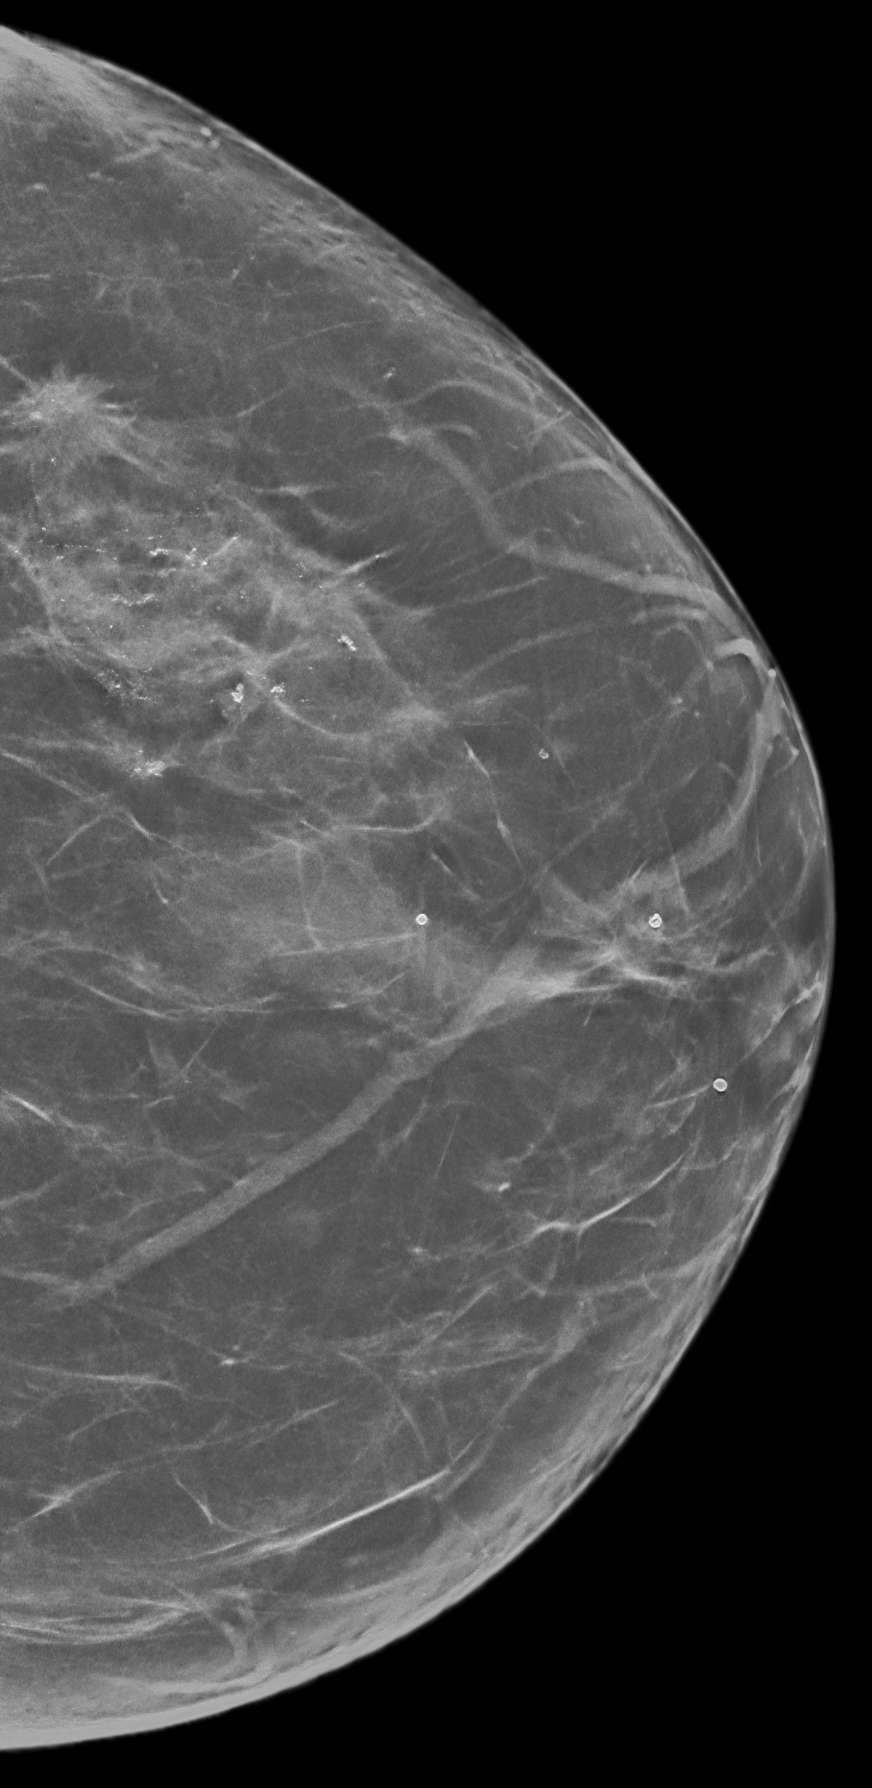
Craniocaudal view, left breast, digital mammogram.
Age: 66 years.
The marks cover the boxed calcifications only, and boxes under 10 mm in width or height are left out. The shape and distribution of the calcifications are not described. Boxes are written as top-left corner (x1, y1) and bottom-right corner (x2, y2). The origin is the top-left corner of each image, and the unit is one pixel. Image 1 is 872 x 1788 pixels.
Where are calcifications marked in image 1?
In image 1, one box marks calcifications, at {"x1": 10, "y1": 487, "x2": 411, "y2": 782}.
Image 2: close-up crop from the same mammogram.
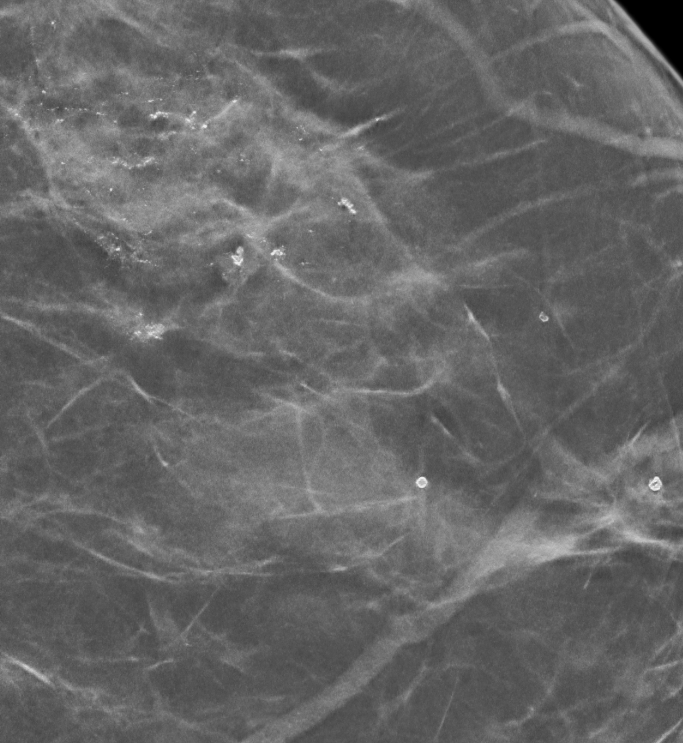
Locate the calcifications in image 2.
The radiologists marked calcifications in image 2: {"x1": 10, "y1": 50, "x2": 411, "y2": 345}.